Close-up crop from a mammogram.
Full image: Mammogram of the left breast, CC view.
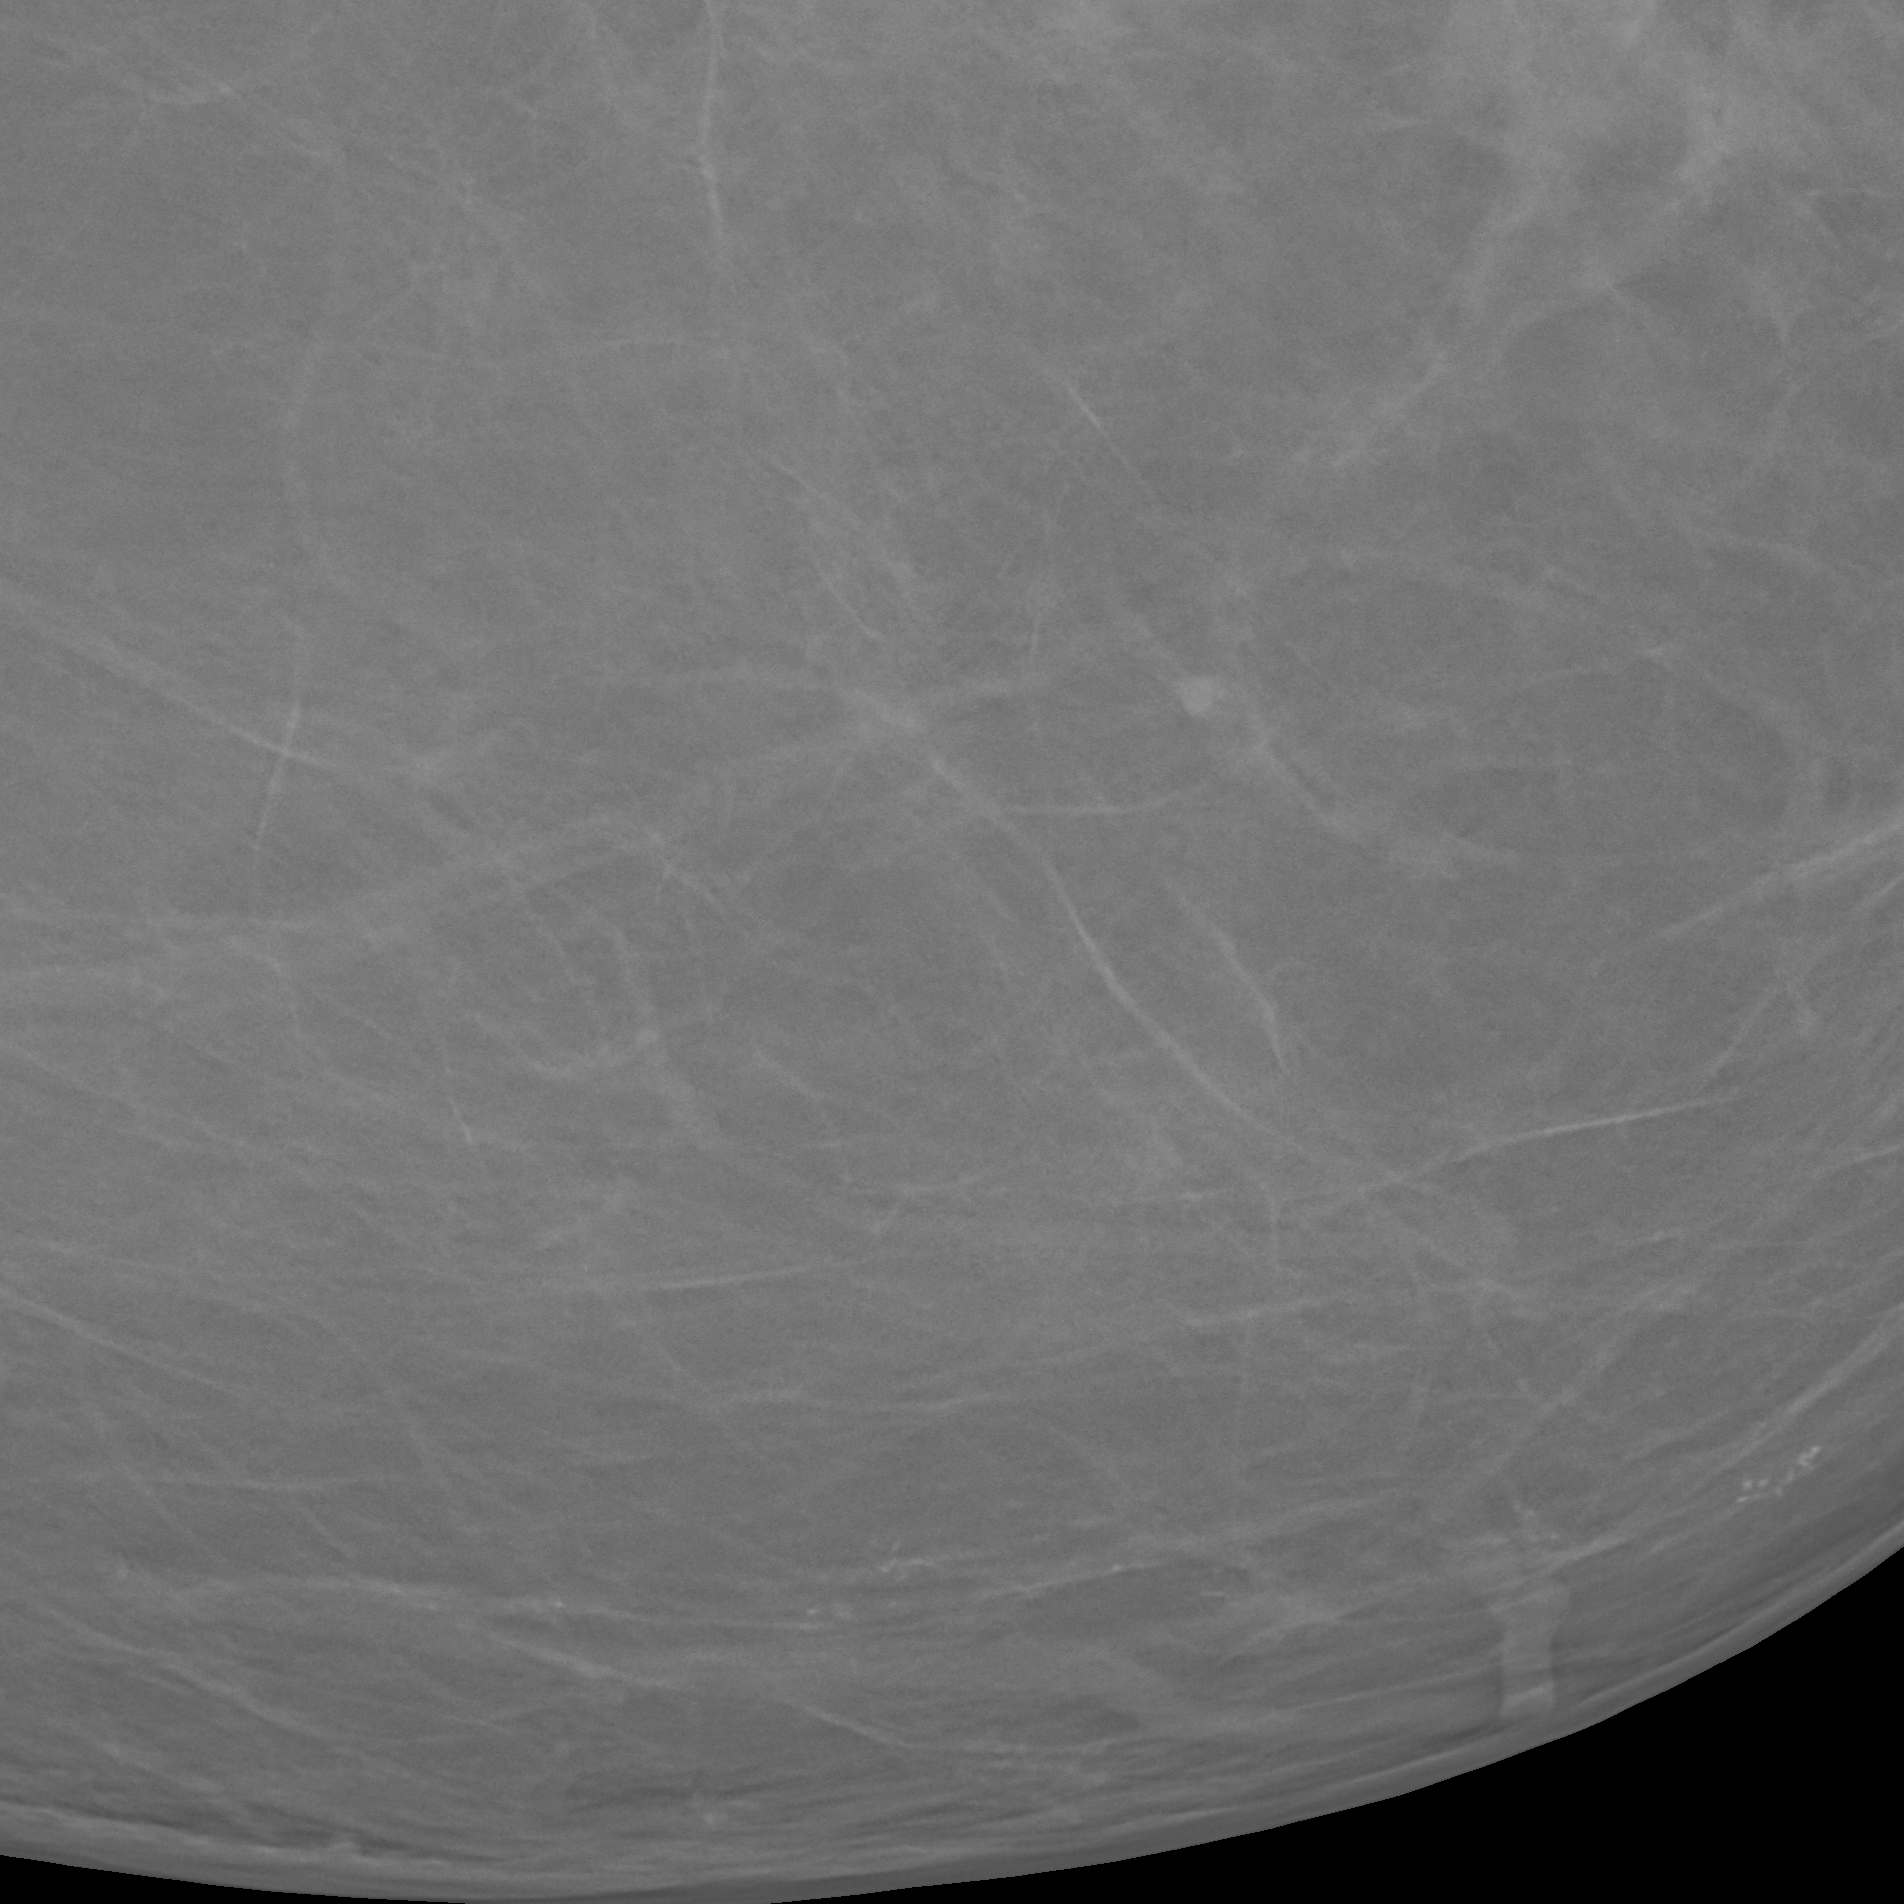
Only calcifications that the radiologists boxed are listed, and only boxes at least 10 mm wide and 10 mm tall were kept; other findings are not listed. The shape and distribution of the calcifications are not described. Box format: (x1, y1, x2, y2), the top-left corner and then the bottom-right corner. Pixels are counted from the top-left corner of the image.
Marked: microcalcifications, at (79, 1340, 1850, 1806).